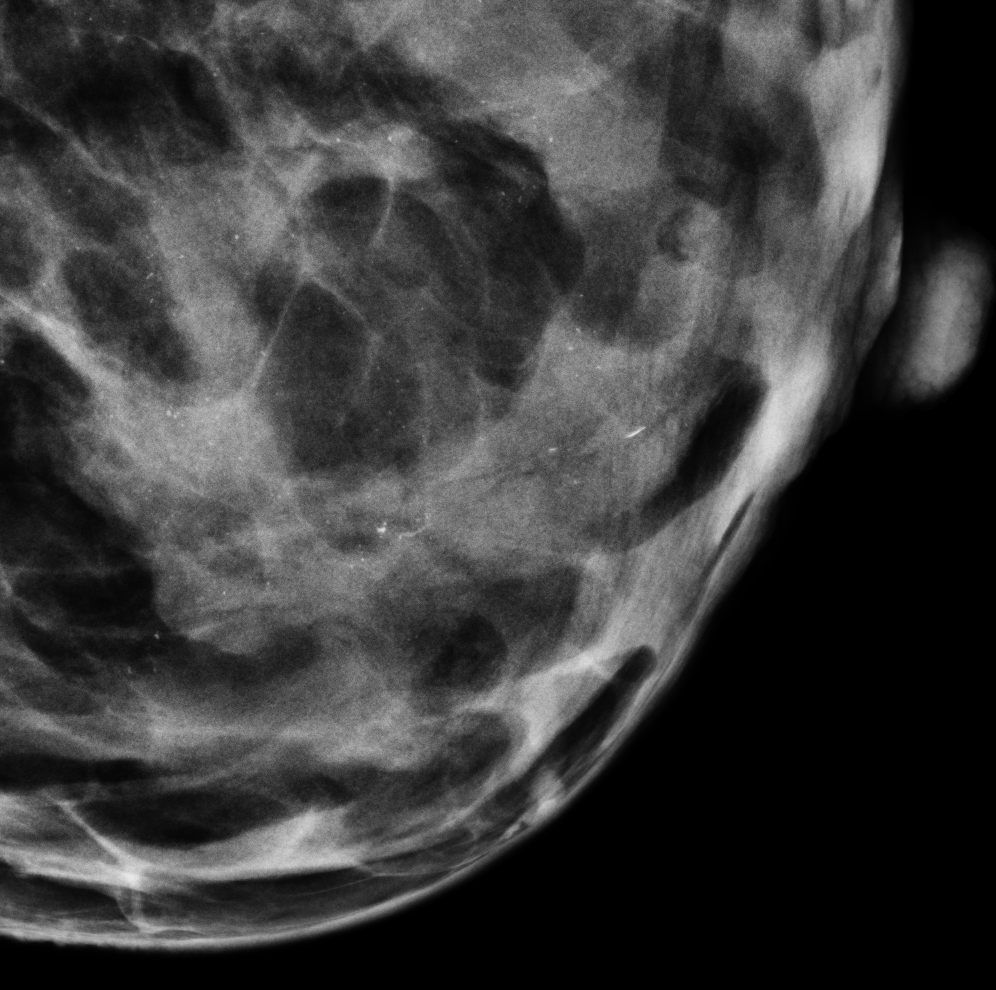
This image is cropped from a mammogram.
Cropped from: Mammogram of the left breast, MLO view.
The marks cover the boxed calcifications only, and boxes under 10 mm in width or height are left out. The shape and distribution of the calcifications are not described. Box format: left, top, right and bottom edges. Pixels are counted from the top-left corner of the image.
{"finding": "microcalcifications", "boxes": [{"left": 52, "top": 272, "right": 371, "bottom": 621}]}